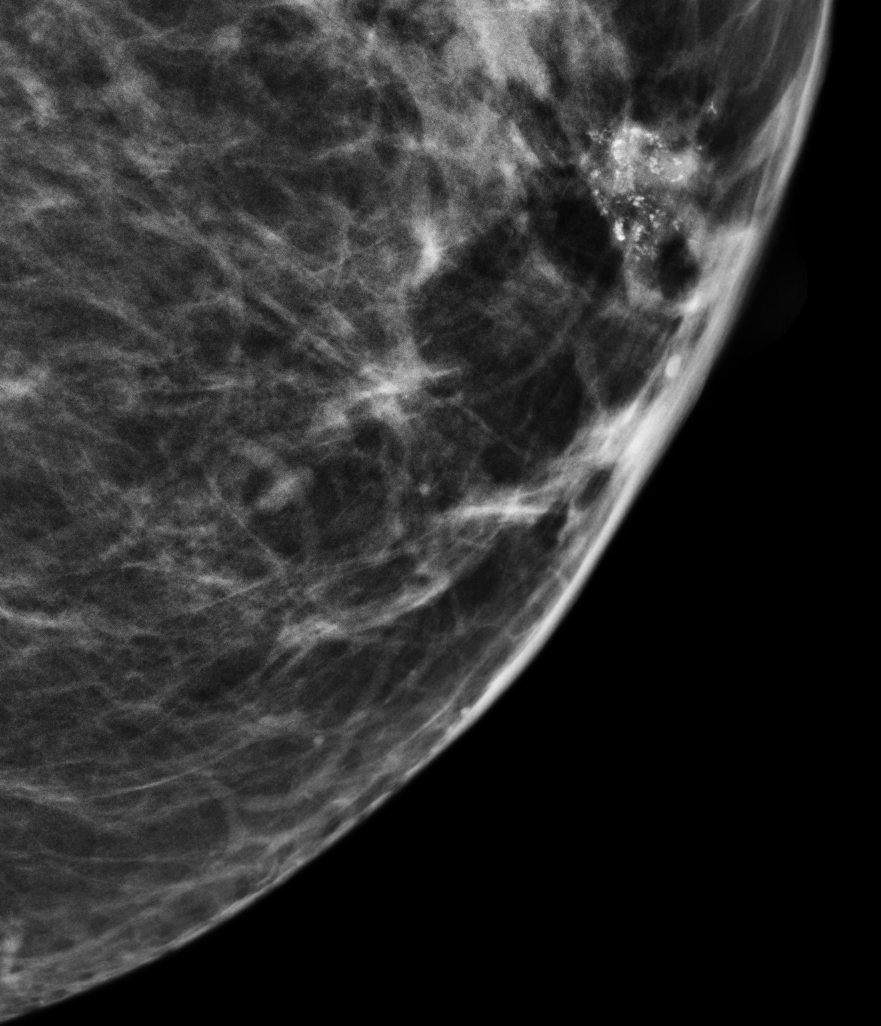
Close-up crop from a mammogram.
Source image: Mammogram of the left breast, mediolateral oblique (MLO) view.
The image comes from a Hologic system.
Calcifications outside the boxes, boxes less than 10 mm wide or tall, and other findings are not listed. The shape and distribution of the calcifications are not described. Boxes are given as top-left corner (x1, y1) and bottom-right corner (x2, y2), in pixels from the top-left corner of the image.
The radiologists marked calcifications: (x1=548, y1=61, x2=750, y2=342).